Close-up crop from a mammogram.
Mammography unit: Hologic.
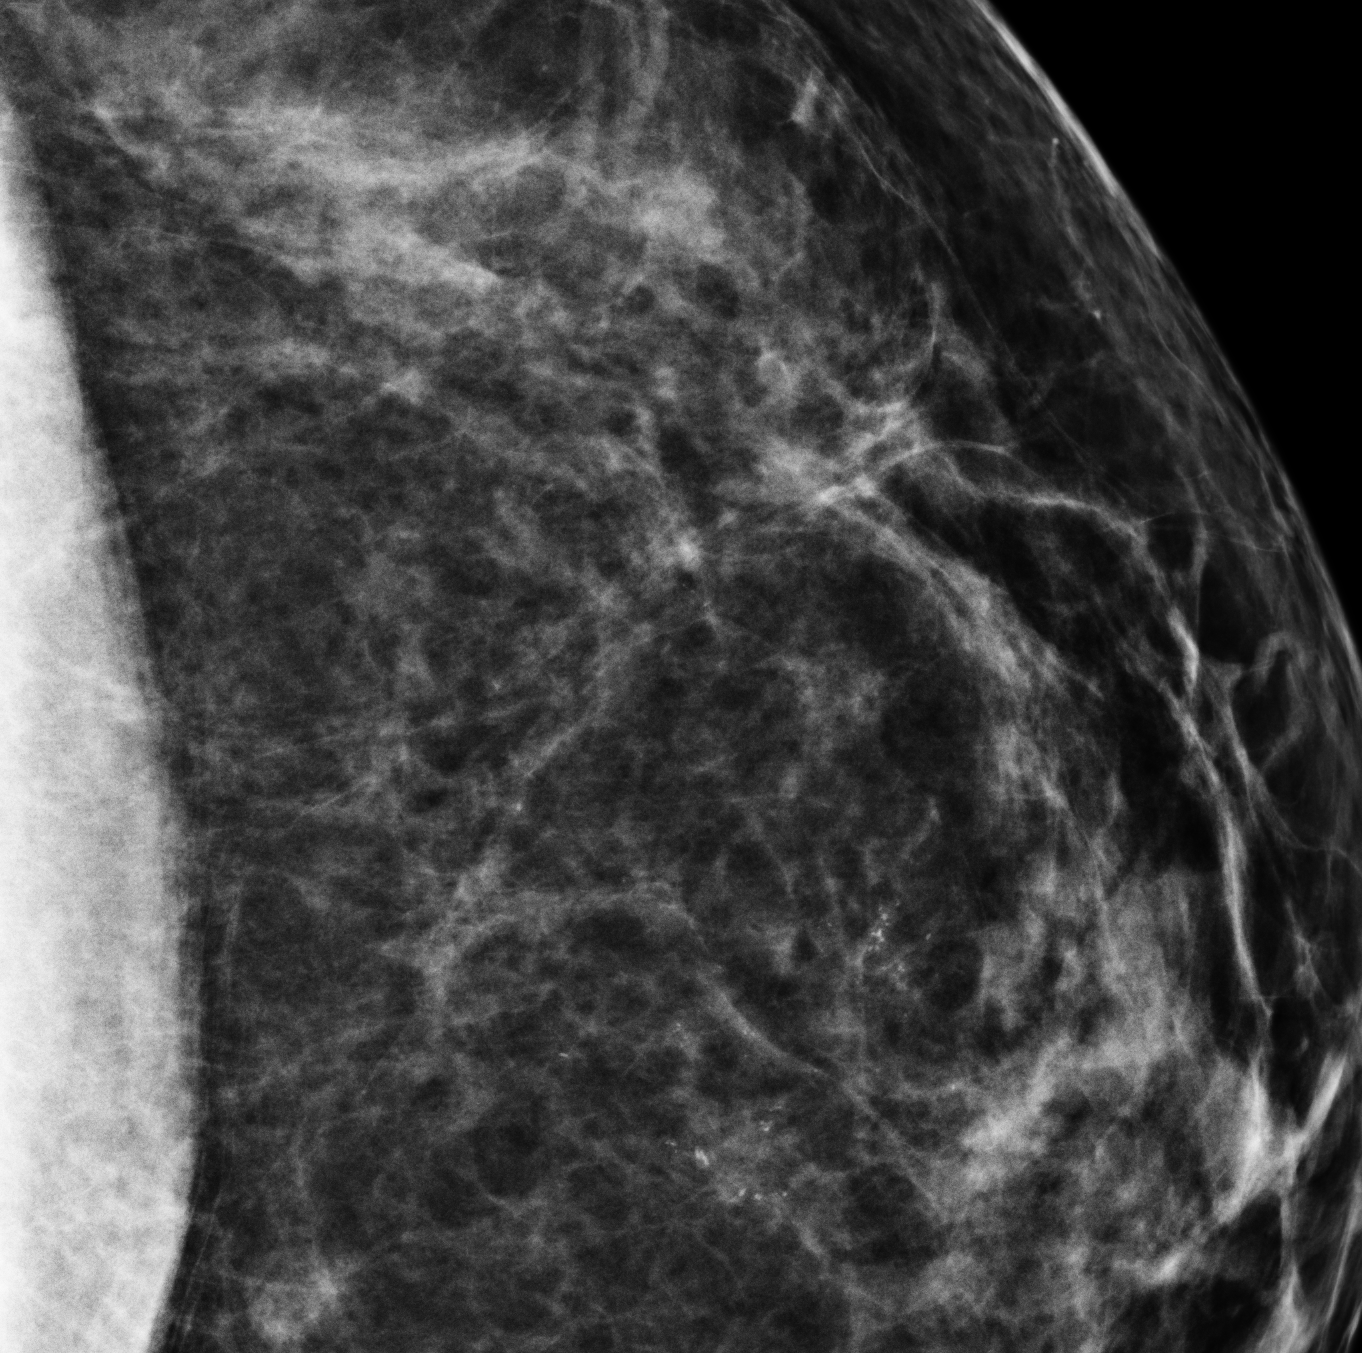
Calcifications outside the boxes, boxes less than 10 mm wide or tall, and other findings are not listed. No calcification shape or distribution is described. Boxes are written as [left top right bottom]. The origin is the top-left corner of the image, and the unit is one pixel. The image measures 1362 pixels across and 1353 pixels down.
The radiologists marked calcifications: [564 833 1127 1255].